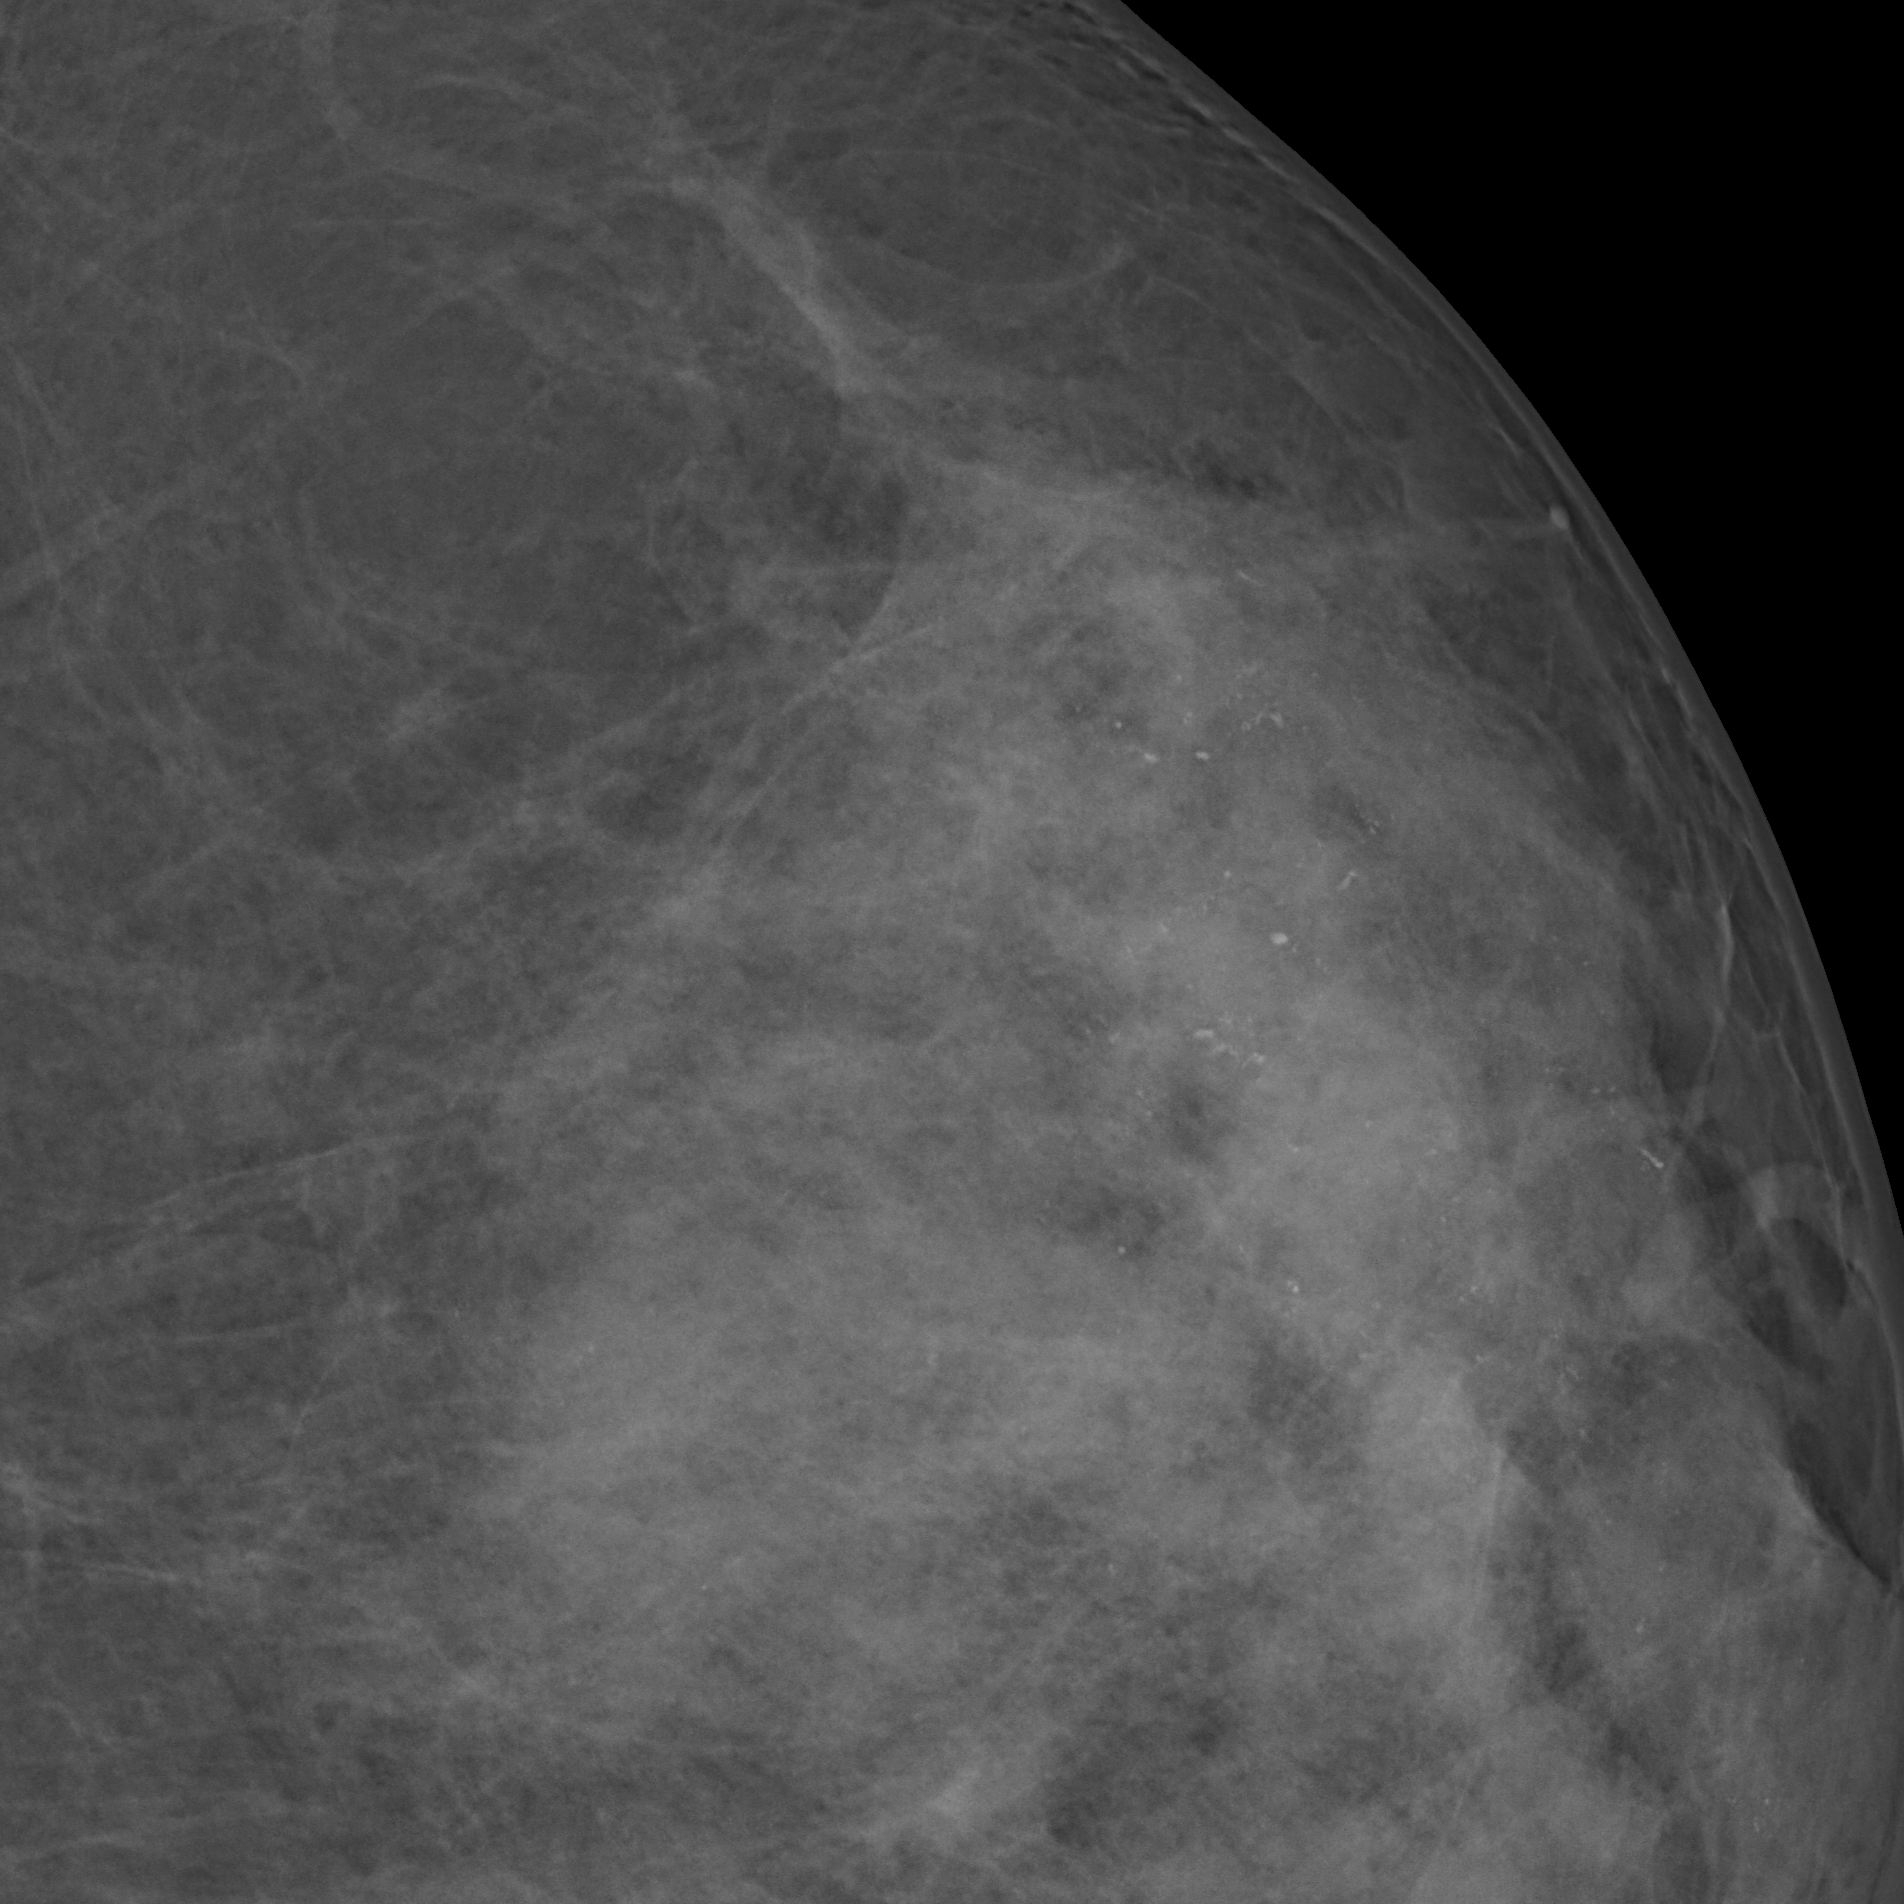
Close-up crop from a mammogram.
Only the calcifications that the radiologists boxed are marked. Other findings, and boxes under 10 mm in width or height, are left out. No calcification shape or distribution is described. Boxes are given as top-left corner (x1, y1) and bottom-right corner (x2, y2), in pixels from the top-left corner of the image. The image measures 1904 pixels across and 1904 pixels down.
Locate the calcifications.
Calcifications are marked (one box): {"x1": 1028, "y1": 636, "x2": 1698, "y2": 1789}.